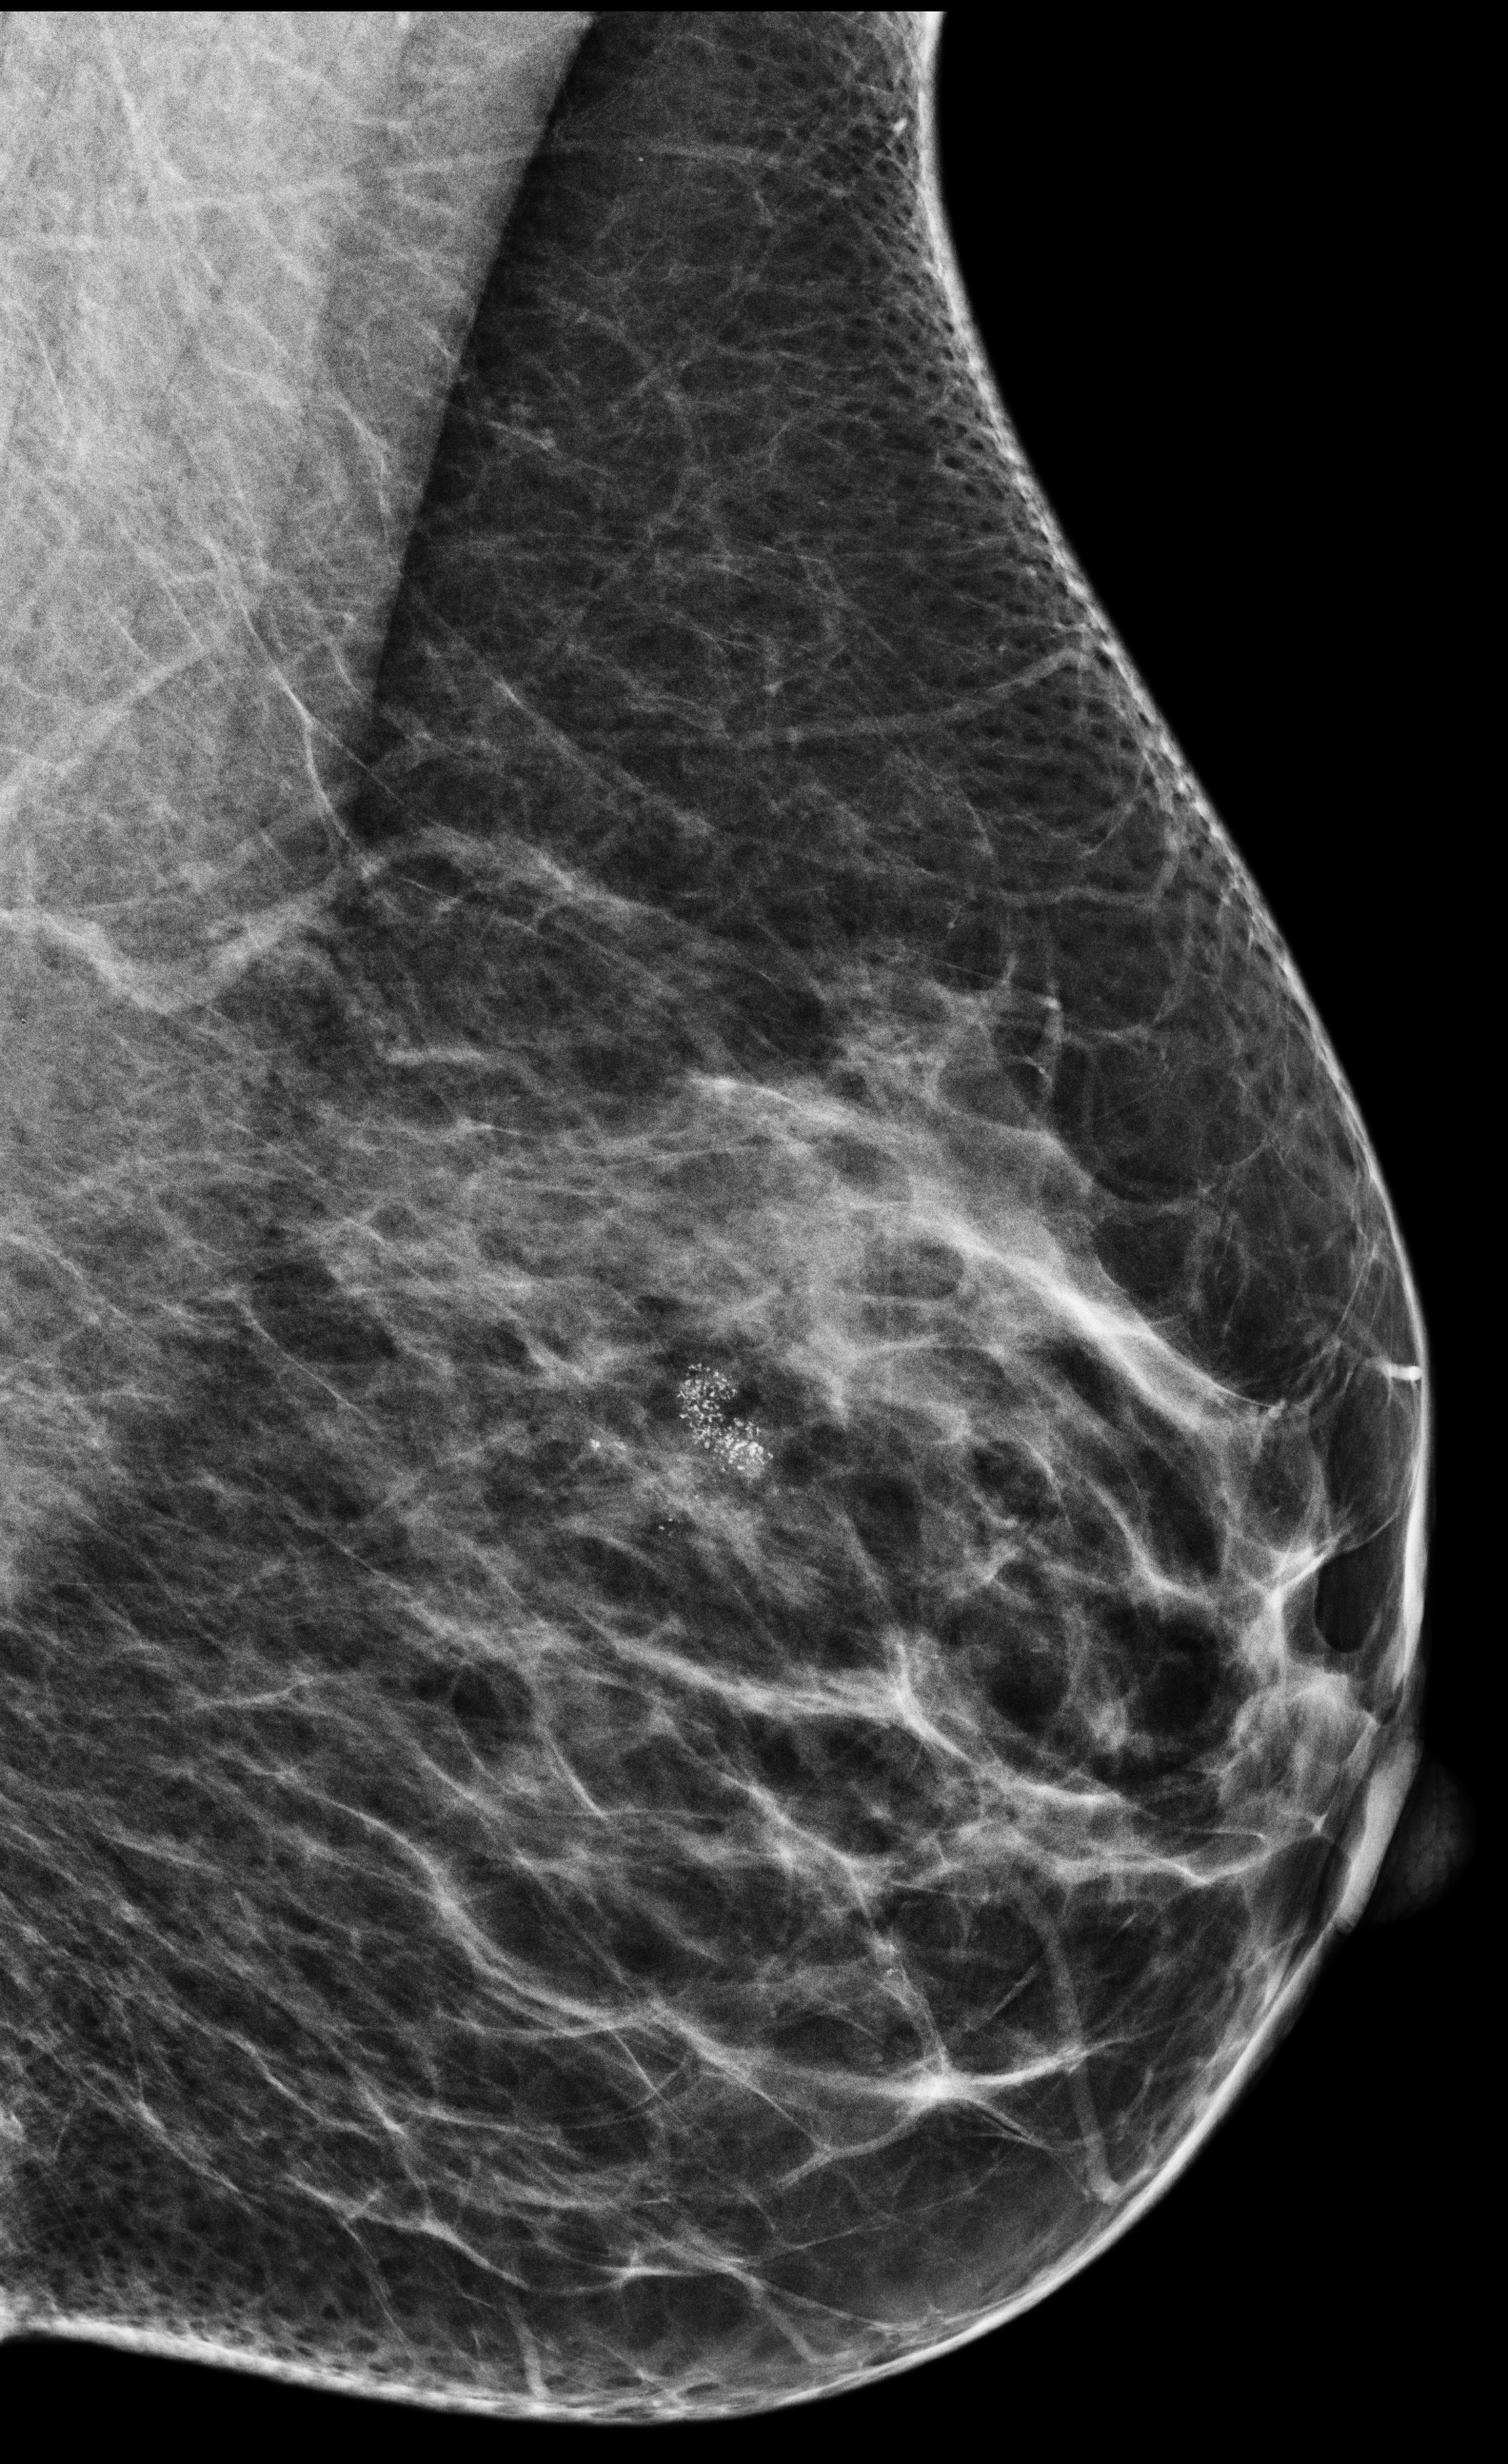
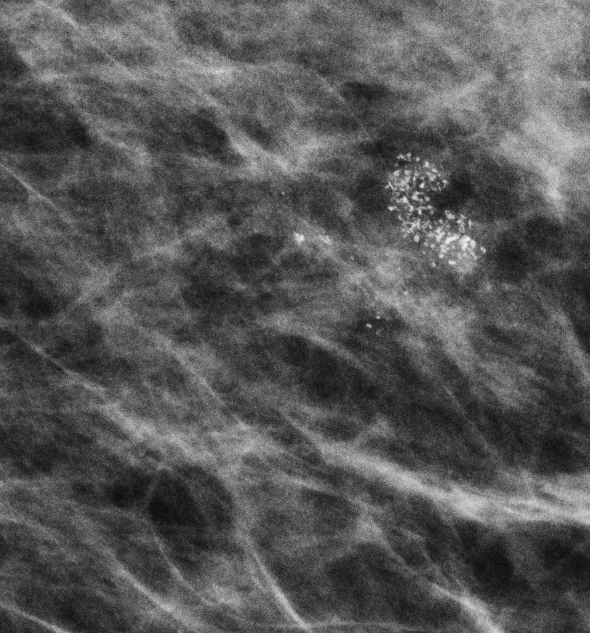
This is the mediolateral oblique (MLO) view of the left breast.
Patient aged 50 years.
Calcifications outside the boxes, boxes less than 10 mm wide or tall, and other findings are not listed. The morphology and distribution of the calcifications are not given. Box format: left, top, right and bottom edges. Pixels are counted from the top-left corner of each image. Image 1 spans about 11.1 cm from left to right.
Marked microcalcifications in image 1: (left=641, top=1346, right=808, bottom=1523)
Box size (width x height): about 12 x 13 mm
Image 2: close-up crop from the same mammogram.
Marked microcalcifications in image 2: (left=347, top=135, right=523, bottom=321)